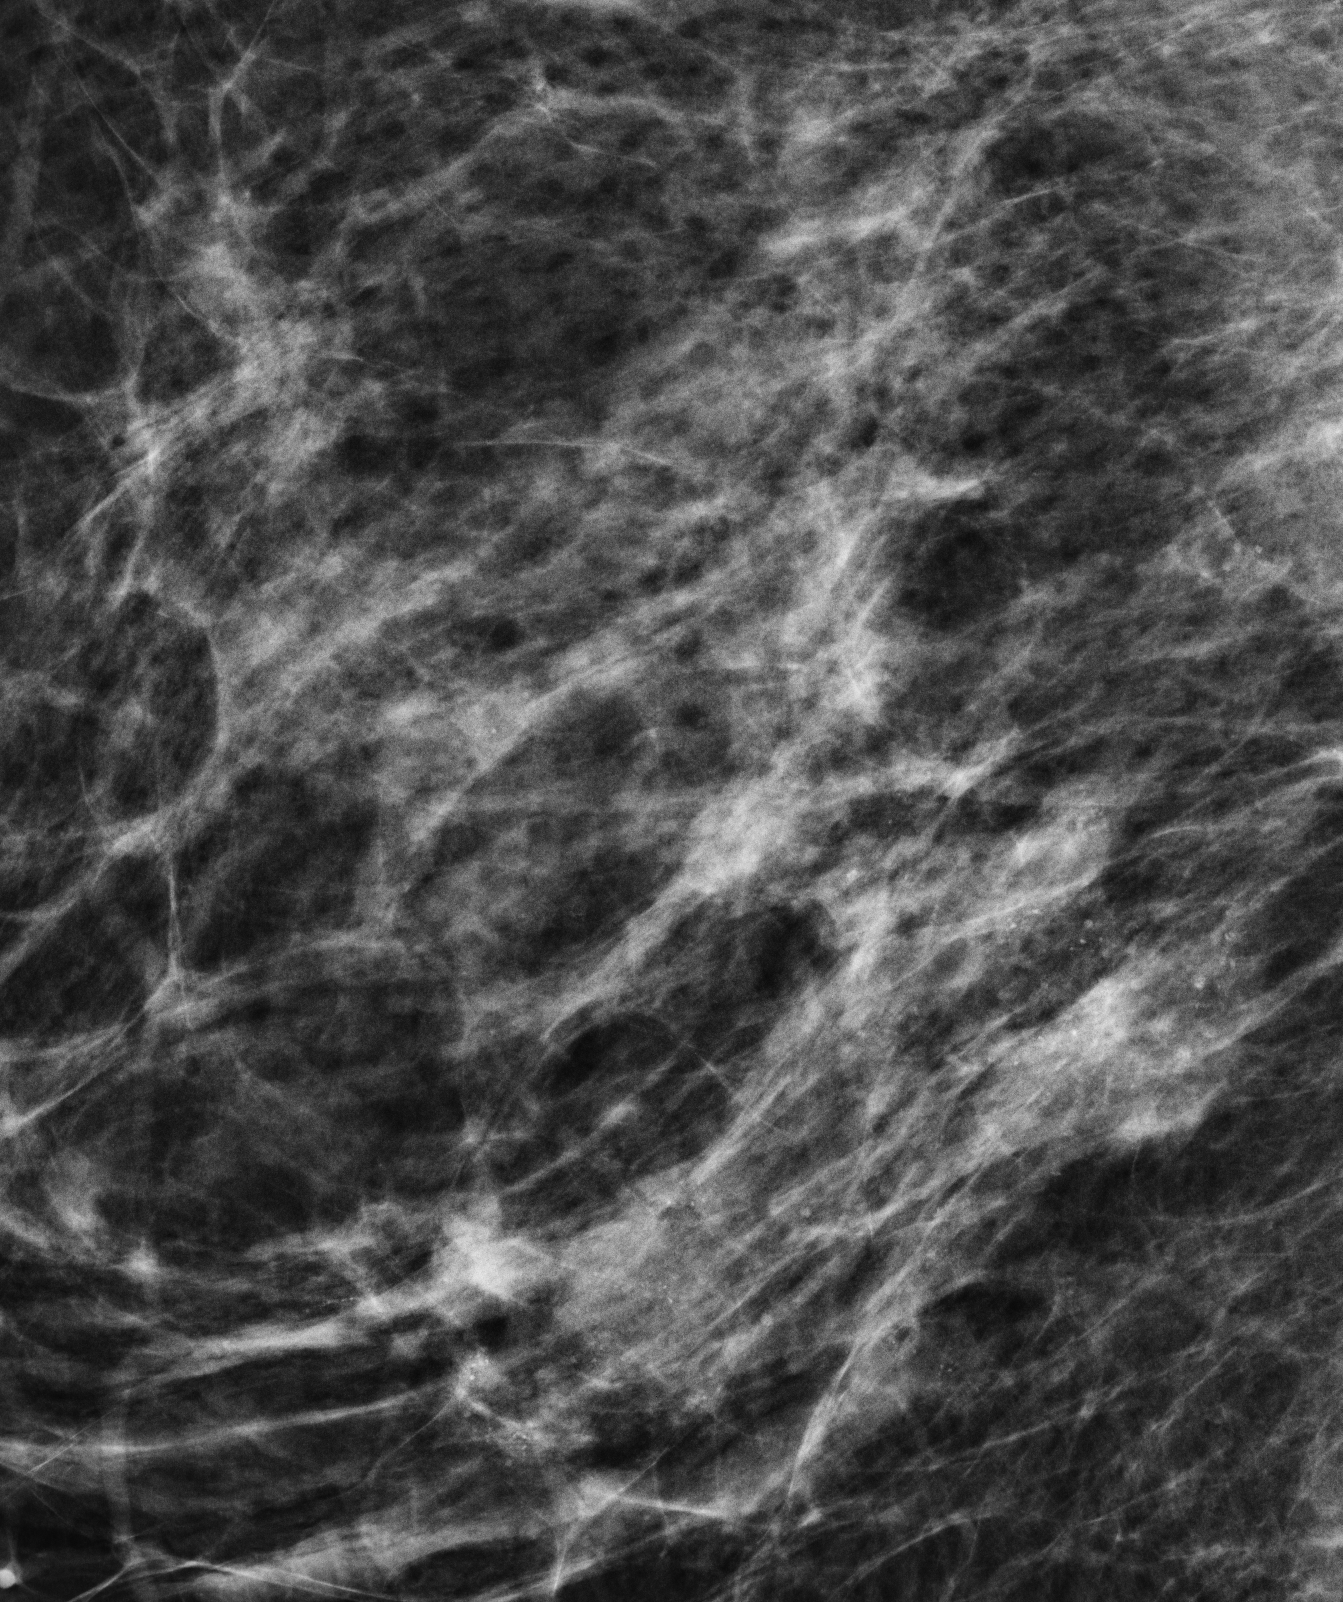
Part of a mammogram, cropped from the full view.
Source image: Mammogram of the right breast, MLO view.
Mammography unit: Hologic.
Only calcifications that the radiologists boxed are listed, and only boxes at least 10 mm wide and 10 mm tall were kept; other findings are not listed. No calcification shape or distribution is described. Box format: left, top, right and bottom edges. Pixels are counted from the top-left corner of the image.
Marked calcifications: {"left": 923, "top": 849, "right": 1306, "bottom": 1045}